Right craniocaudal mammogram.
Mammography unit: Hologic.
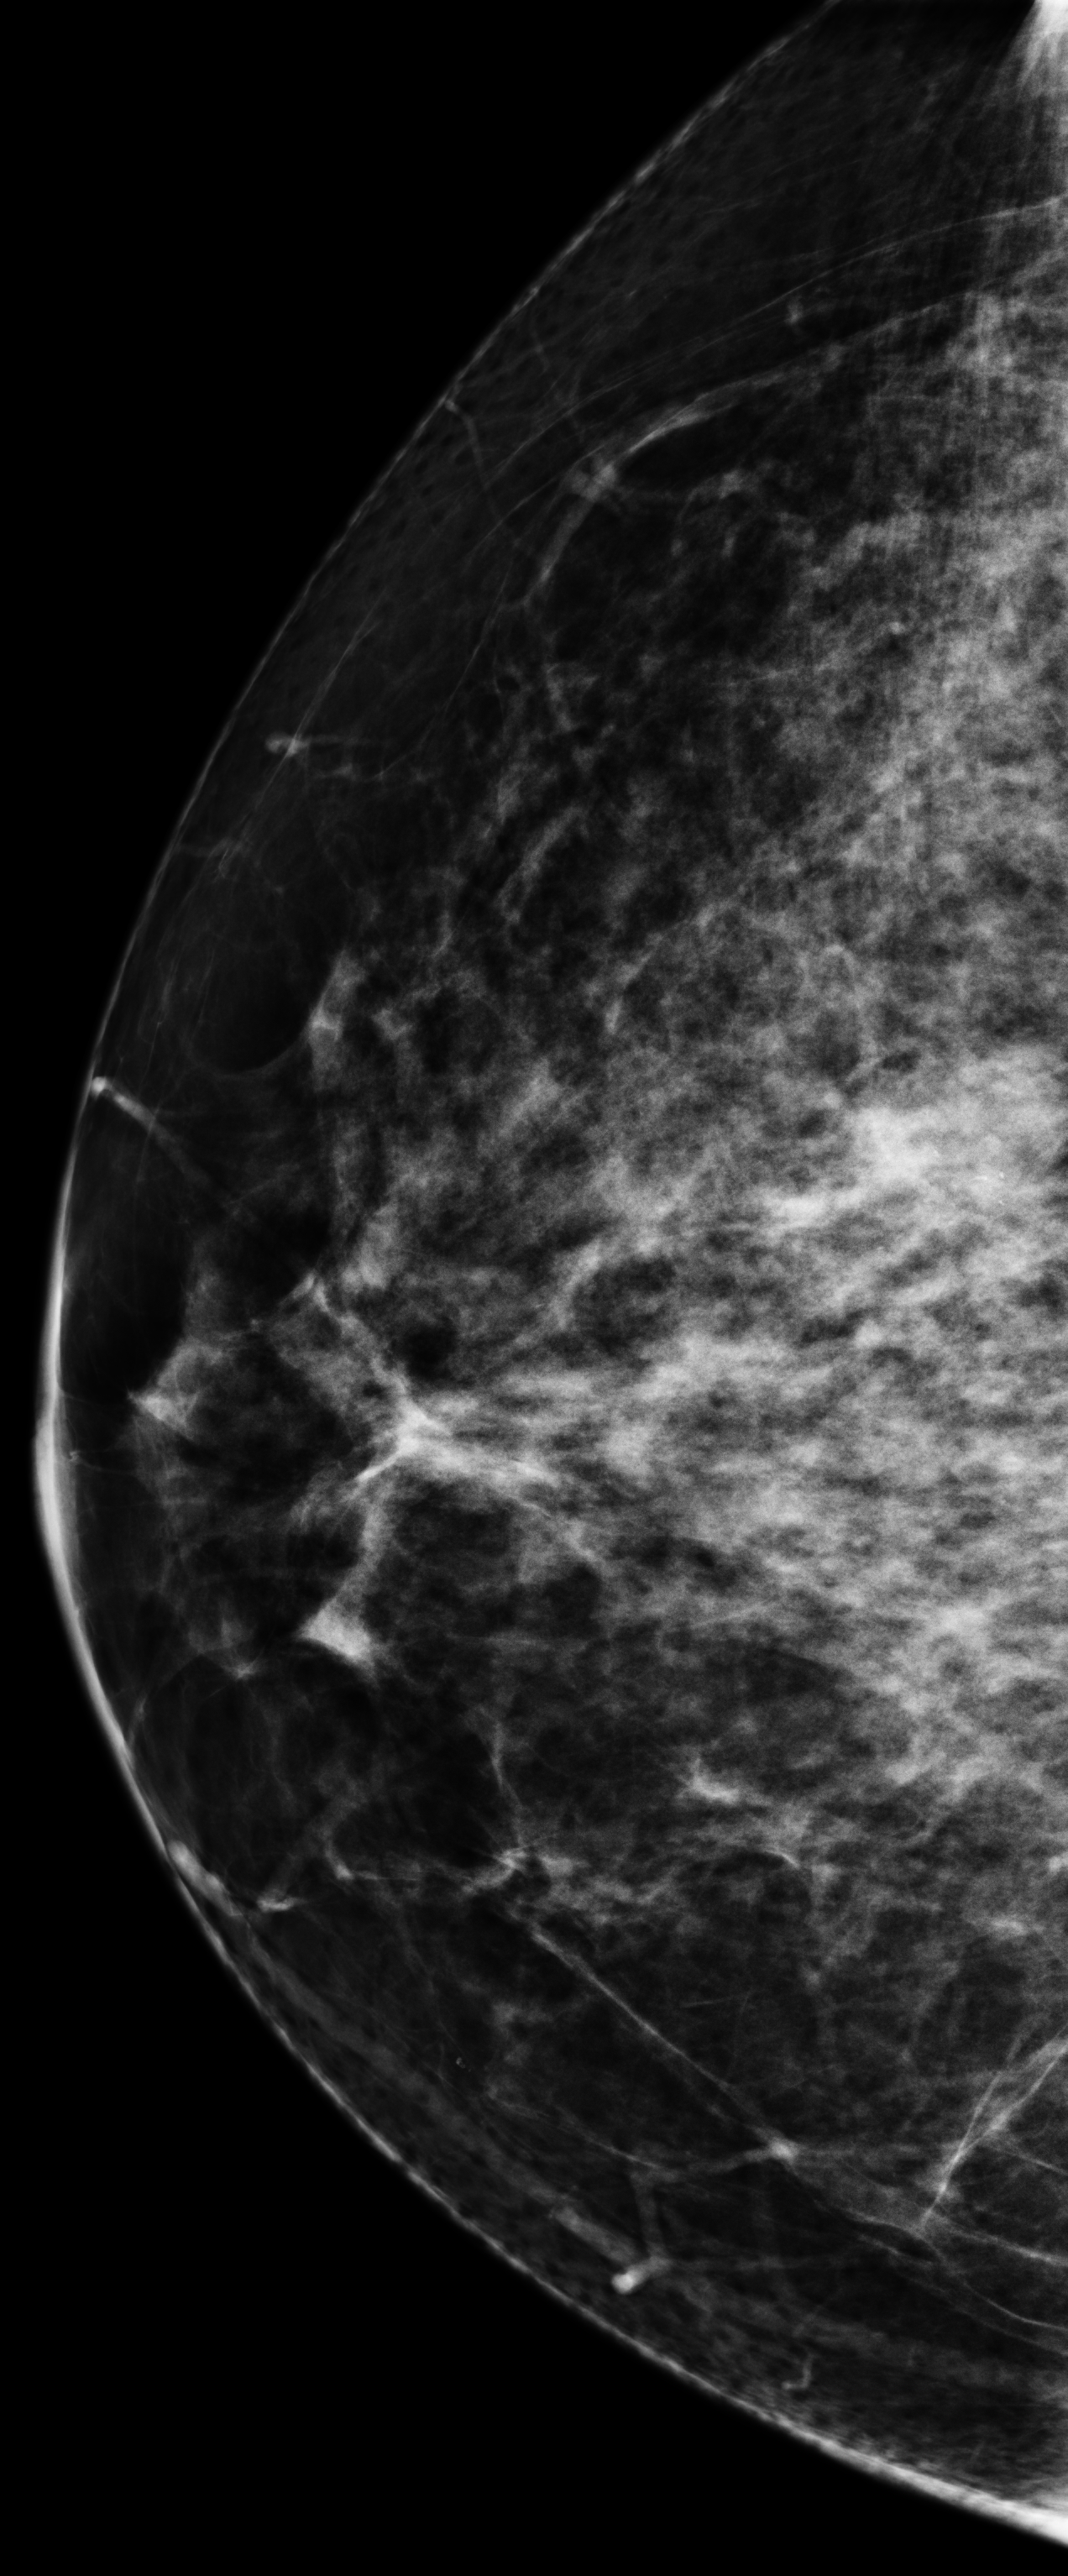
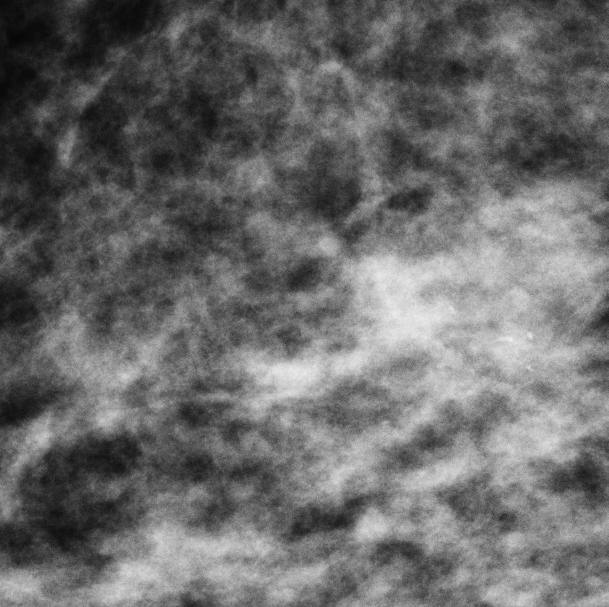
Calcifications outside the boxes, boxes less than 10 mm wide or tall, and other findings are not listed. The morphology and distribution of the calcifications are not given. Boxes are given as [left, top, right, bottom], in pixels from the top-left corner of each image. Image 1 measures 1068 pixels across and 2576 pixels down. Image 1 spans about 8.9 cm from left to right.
In image 1, one box marks microcalcifications, at [893, 1099, 1053, 1281].
The box measures about 13 x 15 mm (width x height).
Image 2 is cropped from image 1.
Within this crop (image 2) the box around the marked calcifications lies at [400, 245, 591, 462].